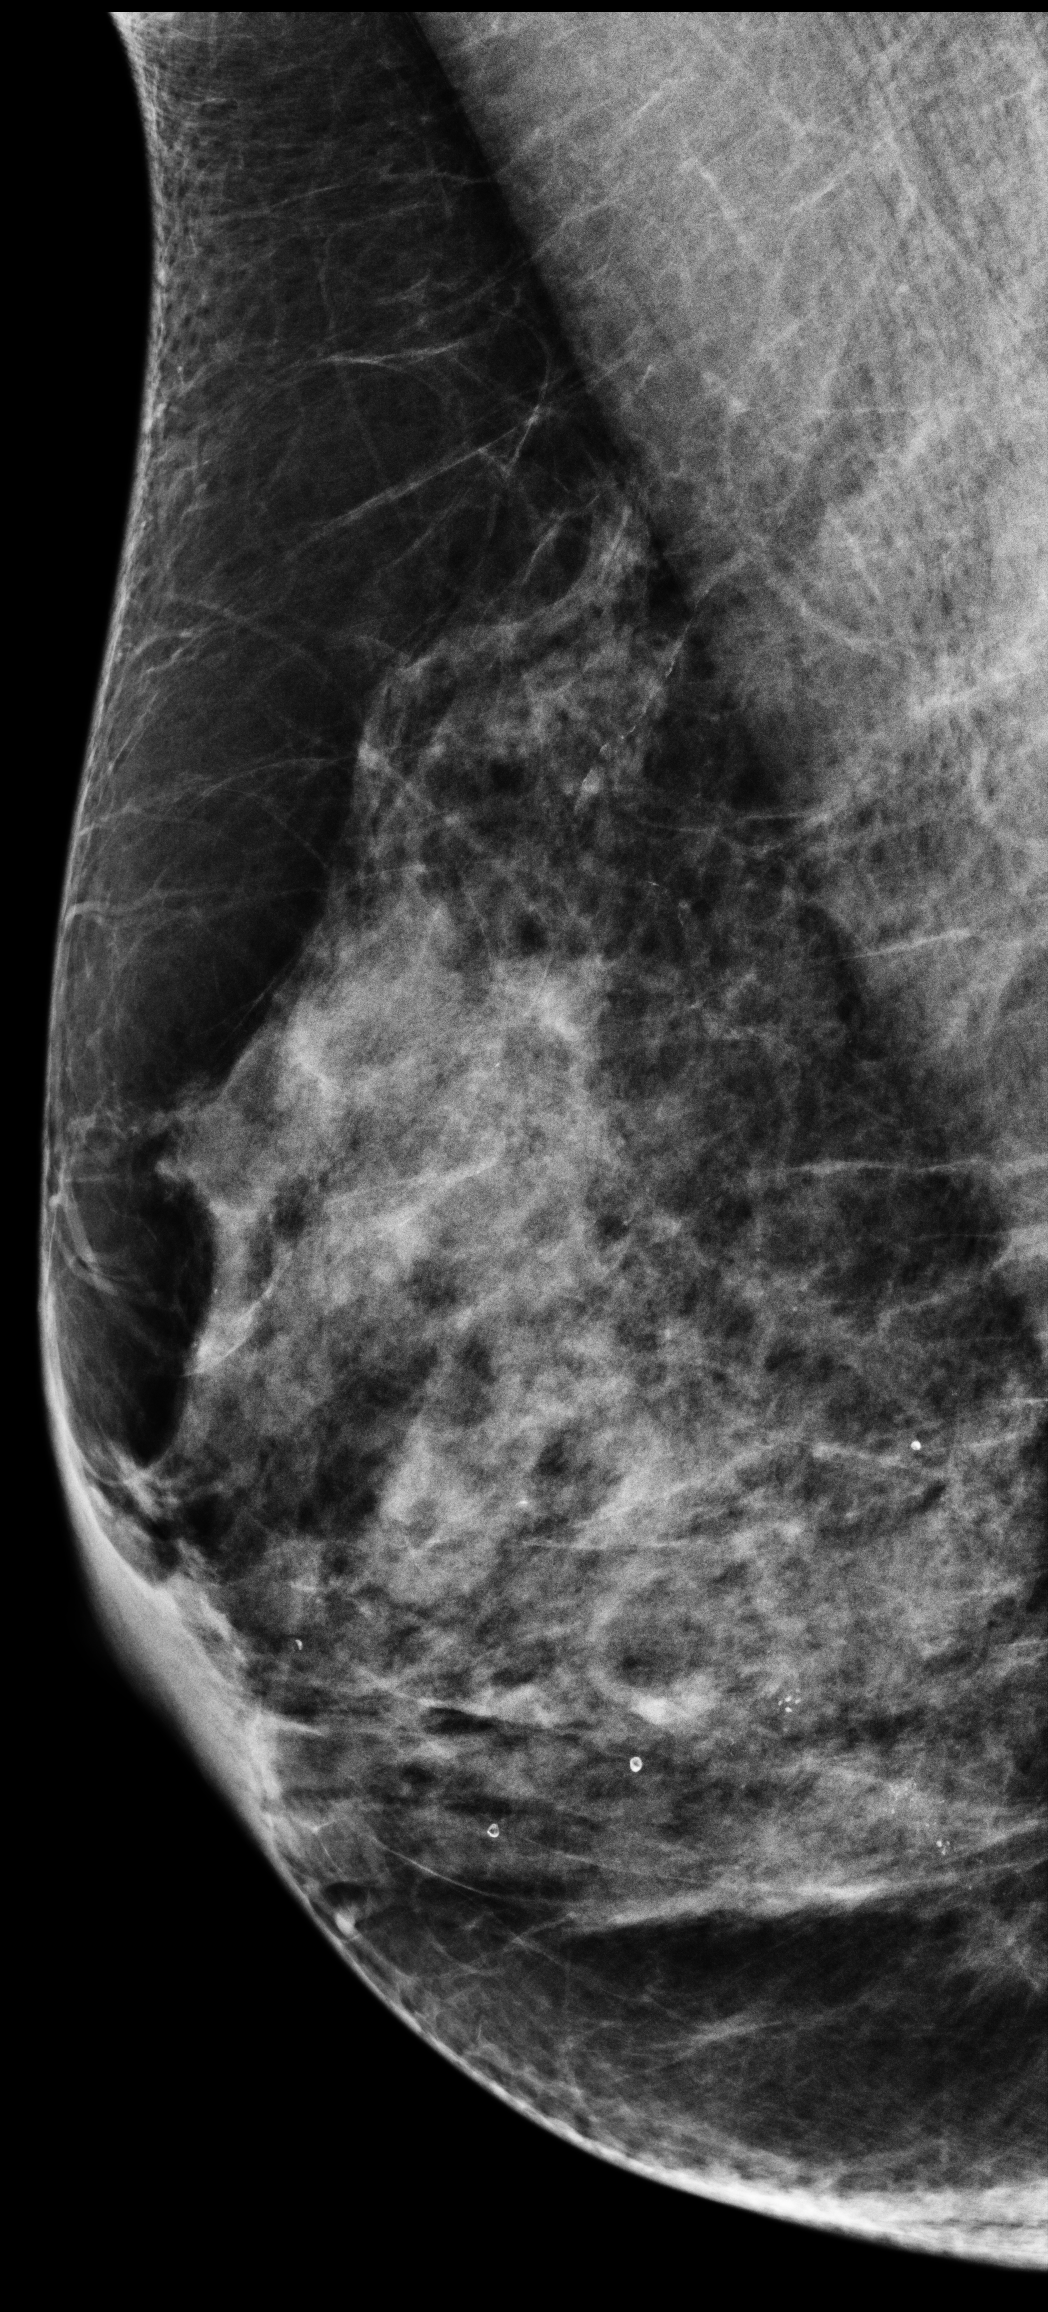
Examination: mammography. Right breast, mediolateral oblique (MLO) view.
Acquired on a Hologic unit.
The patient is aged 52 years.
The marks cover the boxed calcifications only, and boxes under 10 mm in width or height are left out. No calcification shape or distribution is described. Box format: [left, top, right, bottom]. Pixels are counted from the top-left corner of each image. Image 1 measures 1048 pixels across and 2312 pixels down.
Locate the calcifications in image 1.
The radiologists marked calcifications in image 1: [757, 1675, 1001, 1871].
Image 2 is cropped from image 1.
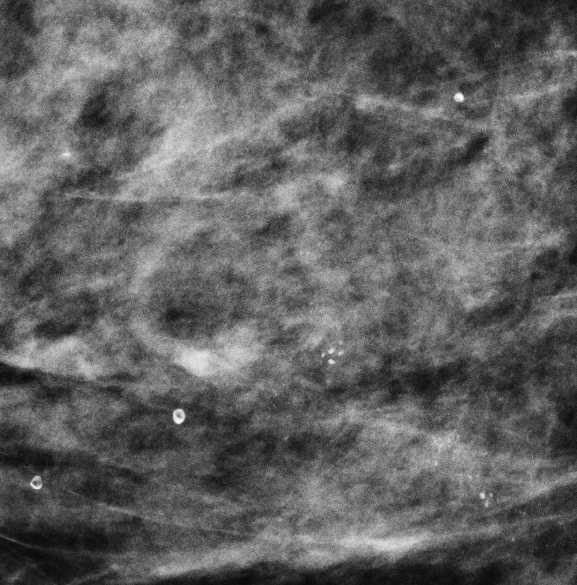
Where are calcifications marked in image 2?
Within this crop (image 2) the box around the marked calcifications lies at [300, 327, 544, 523].